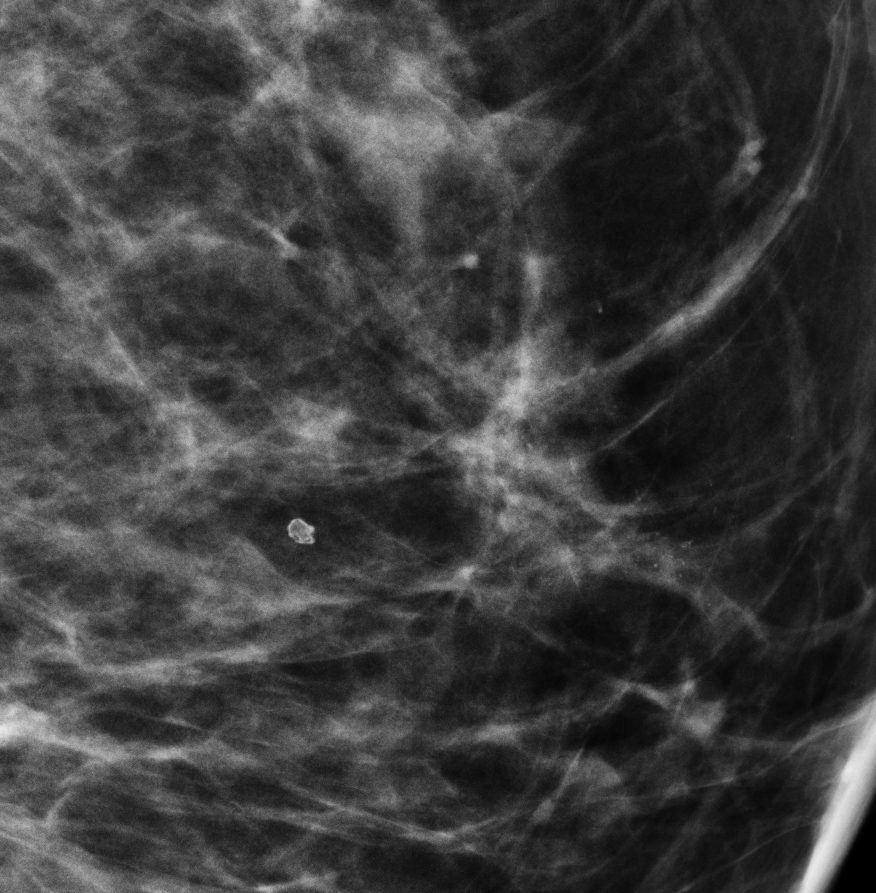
This image is cropped from a mammogram.
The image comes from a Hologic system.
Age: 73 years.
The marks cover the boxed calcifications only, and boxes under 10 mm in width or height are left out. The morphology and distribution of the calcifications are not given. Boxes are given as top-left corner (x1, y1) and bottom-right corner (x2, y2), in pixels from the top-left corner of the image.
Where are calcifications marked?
In the image, one box marks calcifications, at {"x1": 424, "y1": 315, "x2": 752, "y2": 622}.